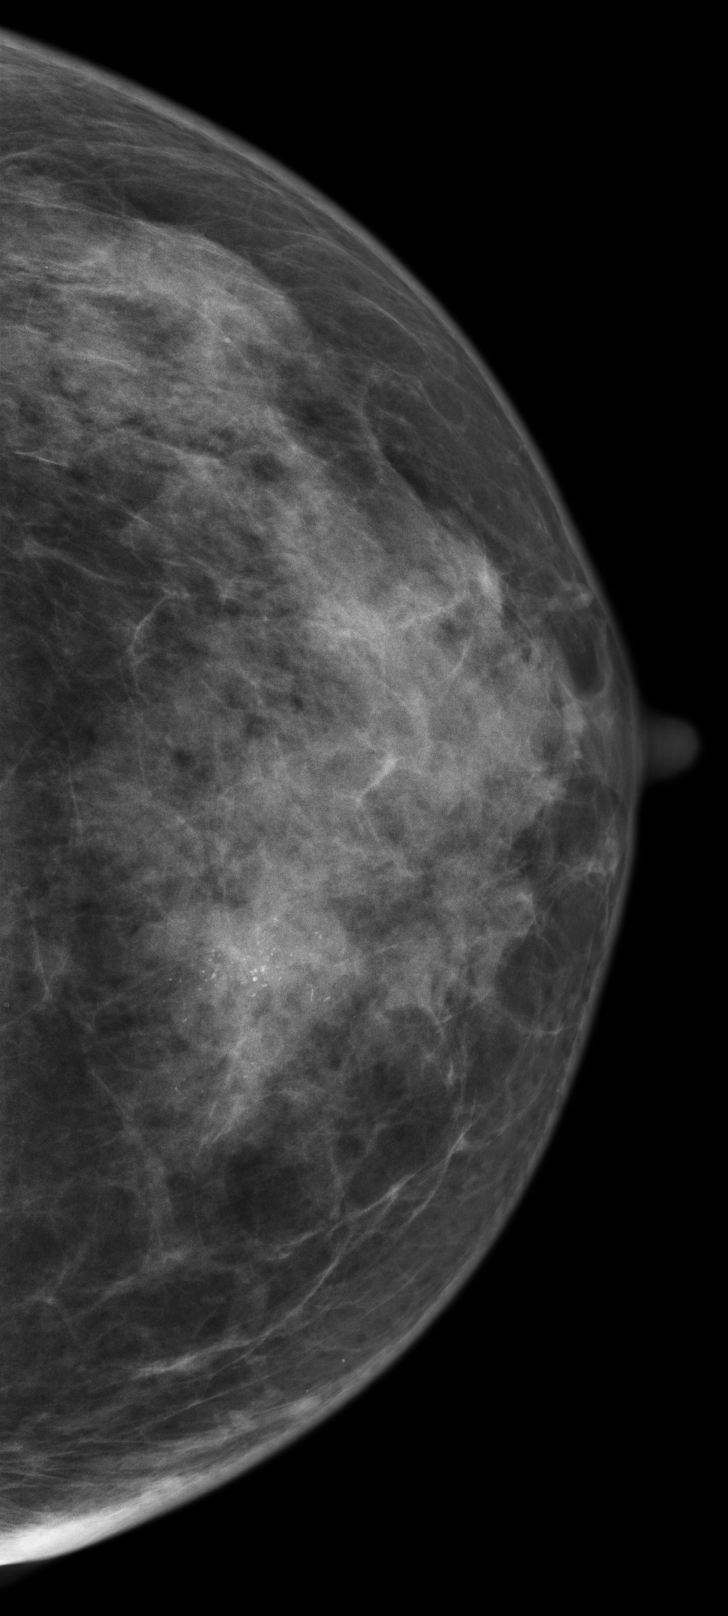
Digital mammography, left breast, craniocaudal projection.
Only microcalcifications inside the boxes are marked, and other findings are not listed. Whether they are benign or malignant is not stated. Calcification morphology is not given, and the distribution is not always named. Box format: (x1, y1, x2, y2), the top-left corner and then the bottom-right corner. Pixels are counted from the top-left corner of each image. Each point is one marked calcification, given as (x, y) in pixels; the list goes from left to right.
Marked in image 1: microcalcifications, at (128, 907, 343, 1114).
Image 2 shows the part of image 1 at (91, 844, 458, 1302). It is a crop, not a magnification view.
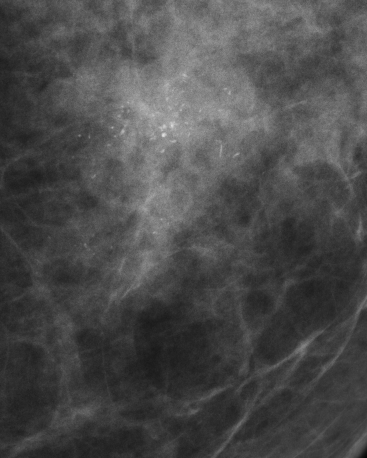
Marked in image 2: microcalcifications, at (37, 63, 252, 270).
Individual microcalcifications marked in image 2 (27): (72, 157), (79, 135), (85, 244), (89, 136), (94, 175), (108, 145), (111, 247), (112, 127), (114, 136), (122, 106), (122, 131), (154, 232), (161, 219), (162, 151), (163, 126), (163, 135), (167, 98), (172, 125), (173, 141), (180, 109), (184, 75), (186, 122), (188, 134), (200, 110), (221, 149), (229, 93), (236, 154).